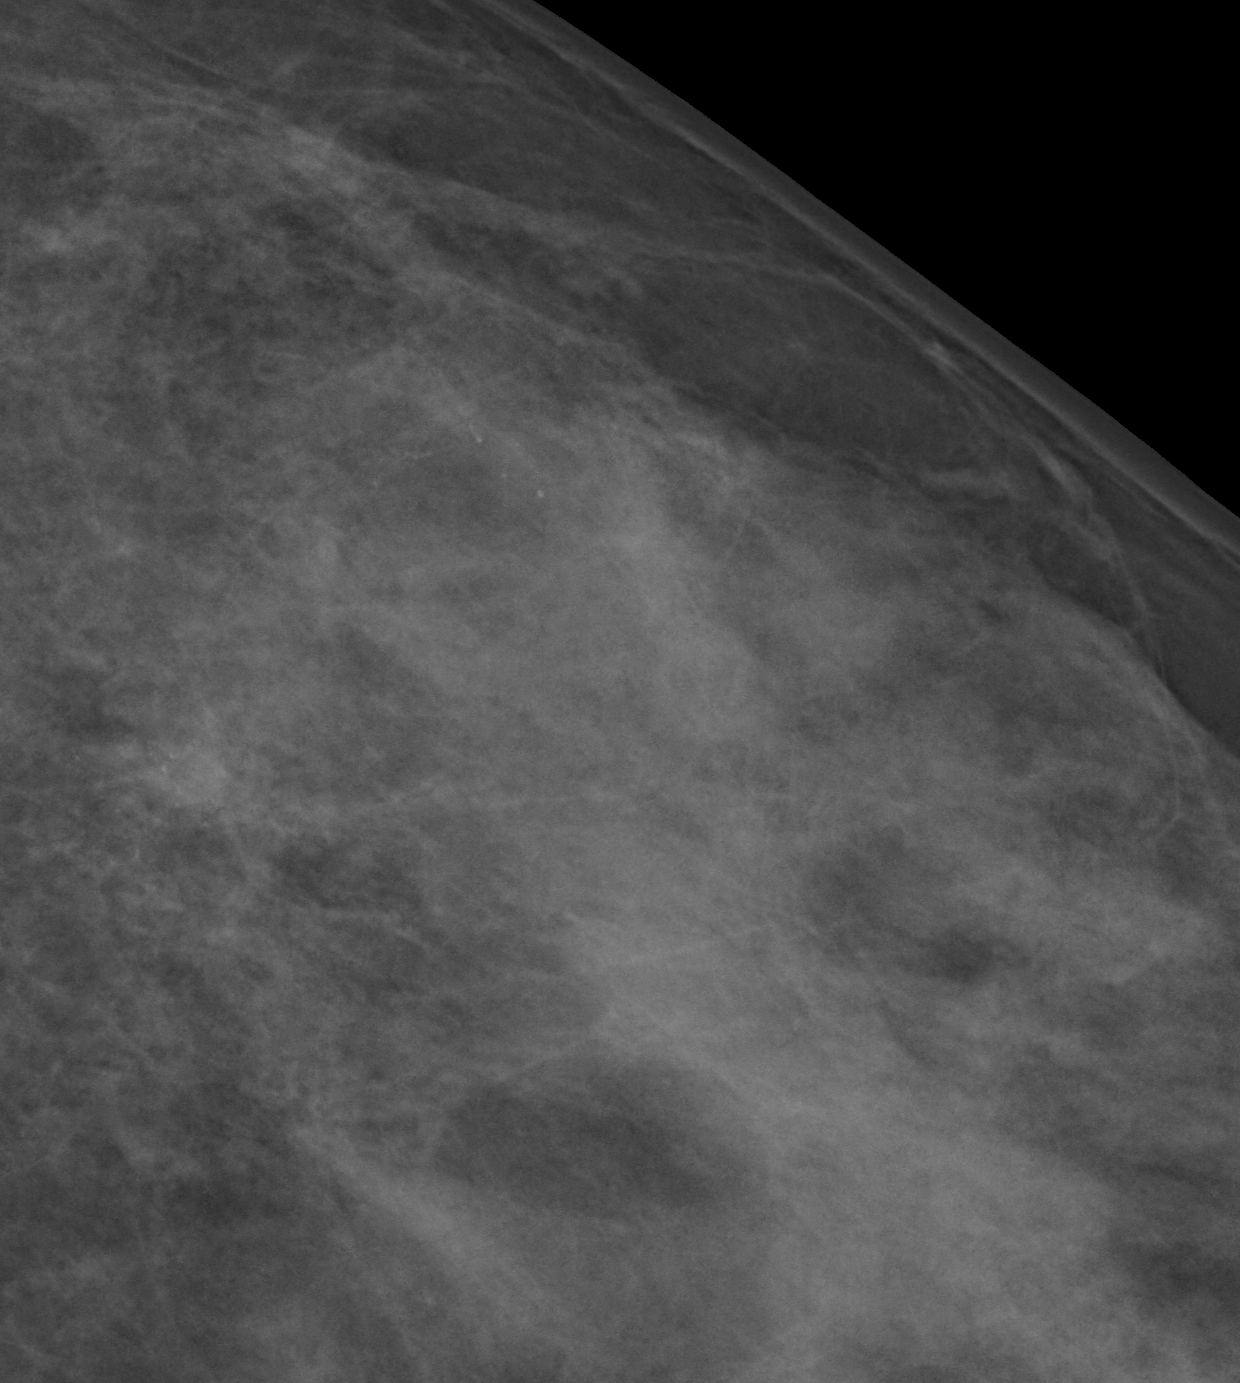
This image is cropped from a mammogram.
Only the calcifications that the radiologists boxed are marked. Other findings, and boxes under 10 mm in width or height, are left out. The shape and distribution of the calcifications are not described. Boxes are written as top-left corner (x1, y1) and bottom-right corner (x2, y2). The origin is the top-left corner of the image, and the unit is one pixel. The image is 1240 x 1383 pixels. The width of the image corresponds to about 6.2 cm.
Marked calcifications: (x1=102, y1=314, x2=630, y2=844)
Box size (width x height): about 26 x 26 mm